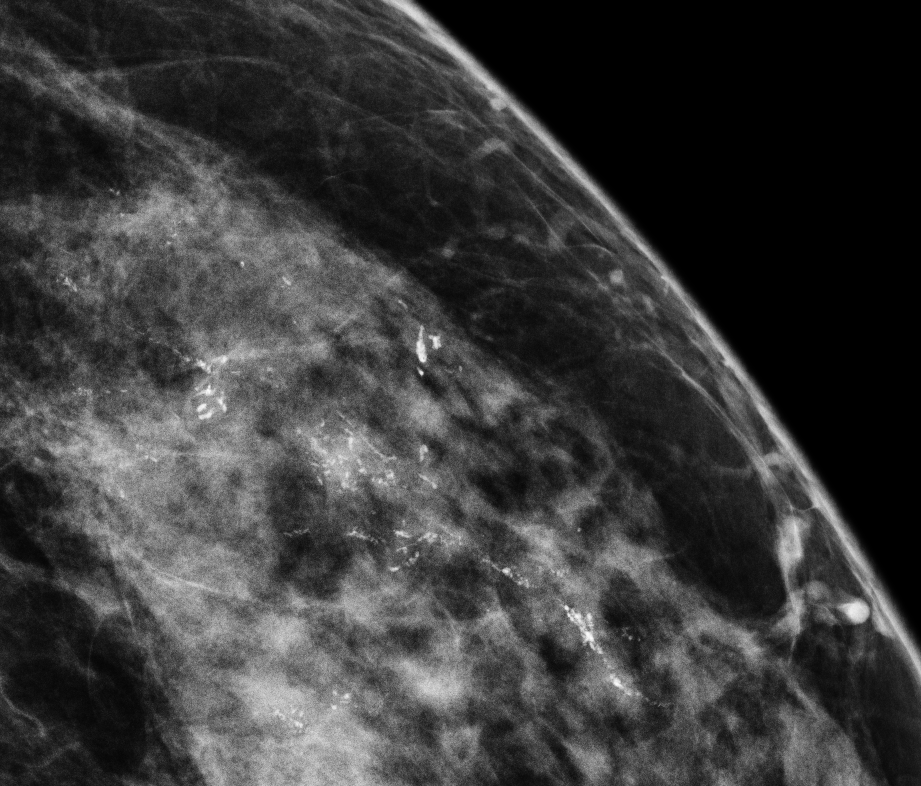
Cropped detail of a digital mammogram.
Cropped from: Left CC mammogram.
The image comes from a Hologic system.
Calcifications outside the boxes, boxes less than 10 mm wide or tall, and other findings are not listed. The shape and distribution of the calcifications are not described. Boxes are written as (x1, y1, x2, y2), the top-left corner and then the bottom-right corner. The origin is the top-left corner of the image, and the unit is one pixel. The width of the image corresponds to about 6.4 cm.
Marked: calcifications, at (106, 307, 305, 459) and (466, 530, 694, 713).
The boxes measure about 14 x 11 mm and 16 x 13 mm (width x height).